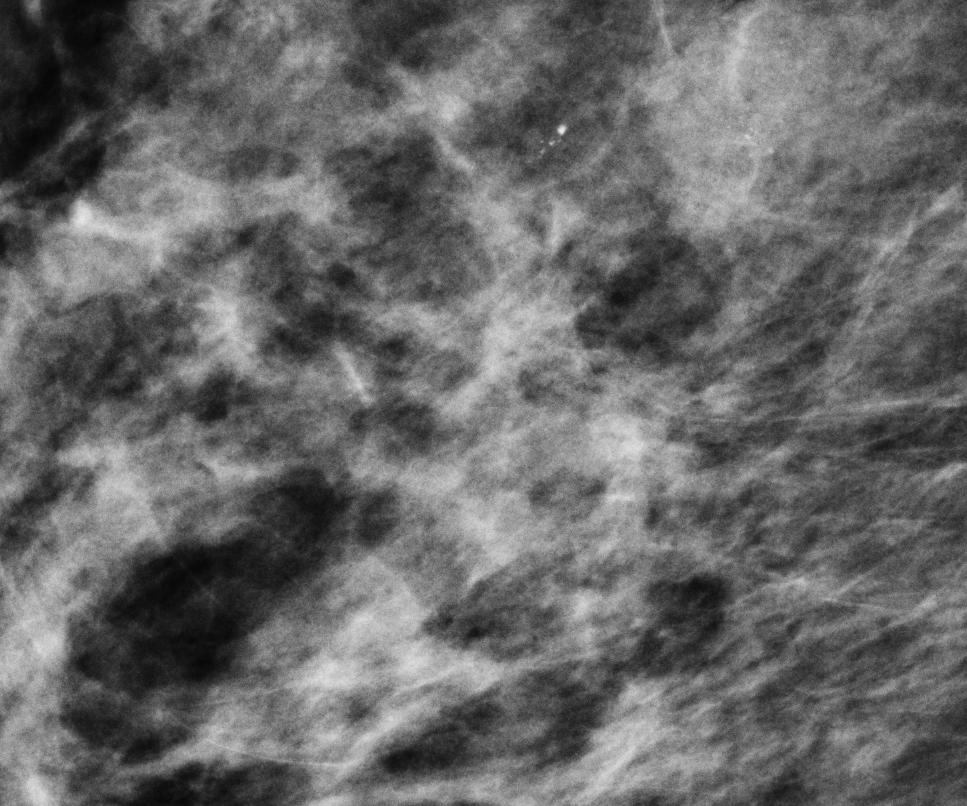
Close-up crop from a mammogram.
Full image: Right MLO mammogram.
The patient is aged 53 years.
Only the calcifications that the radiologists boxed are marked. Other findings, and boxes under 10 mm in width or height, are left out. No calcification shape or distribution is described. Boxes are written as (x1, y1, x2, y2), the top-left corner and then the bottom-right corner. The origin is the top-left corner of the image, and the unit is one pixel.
Marked calcifications: (520, 32, 795, 200)